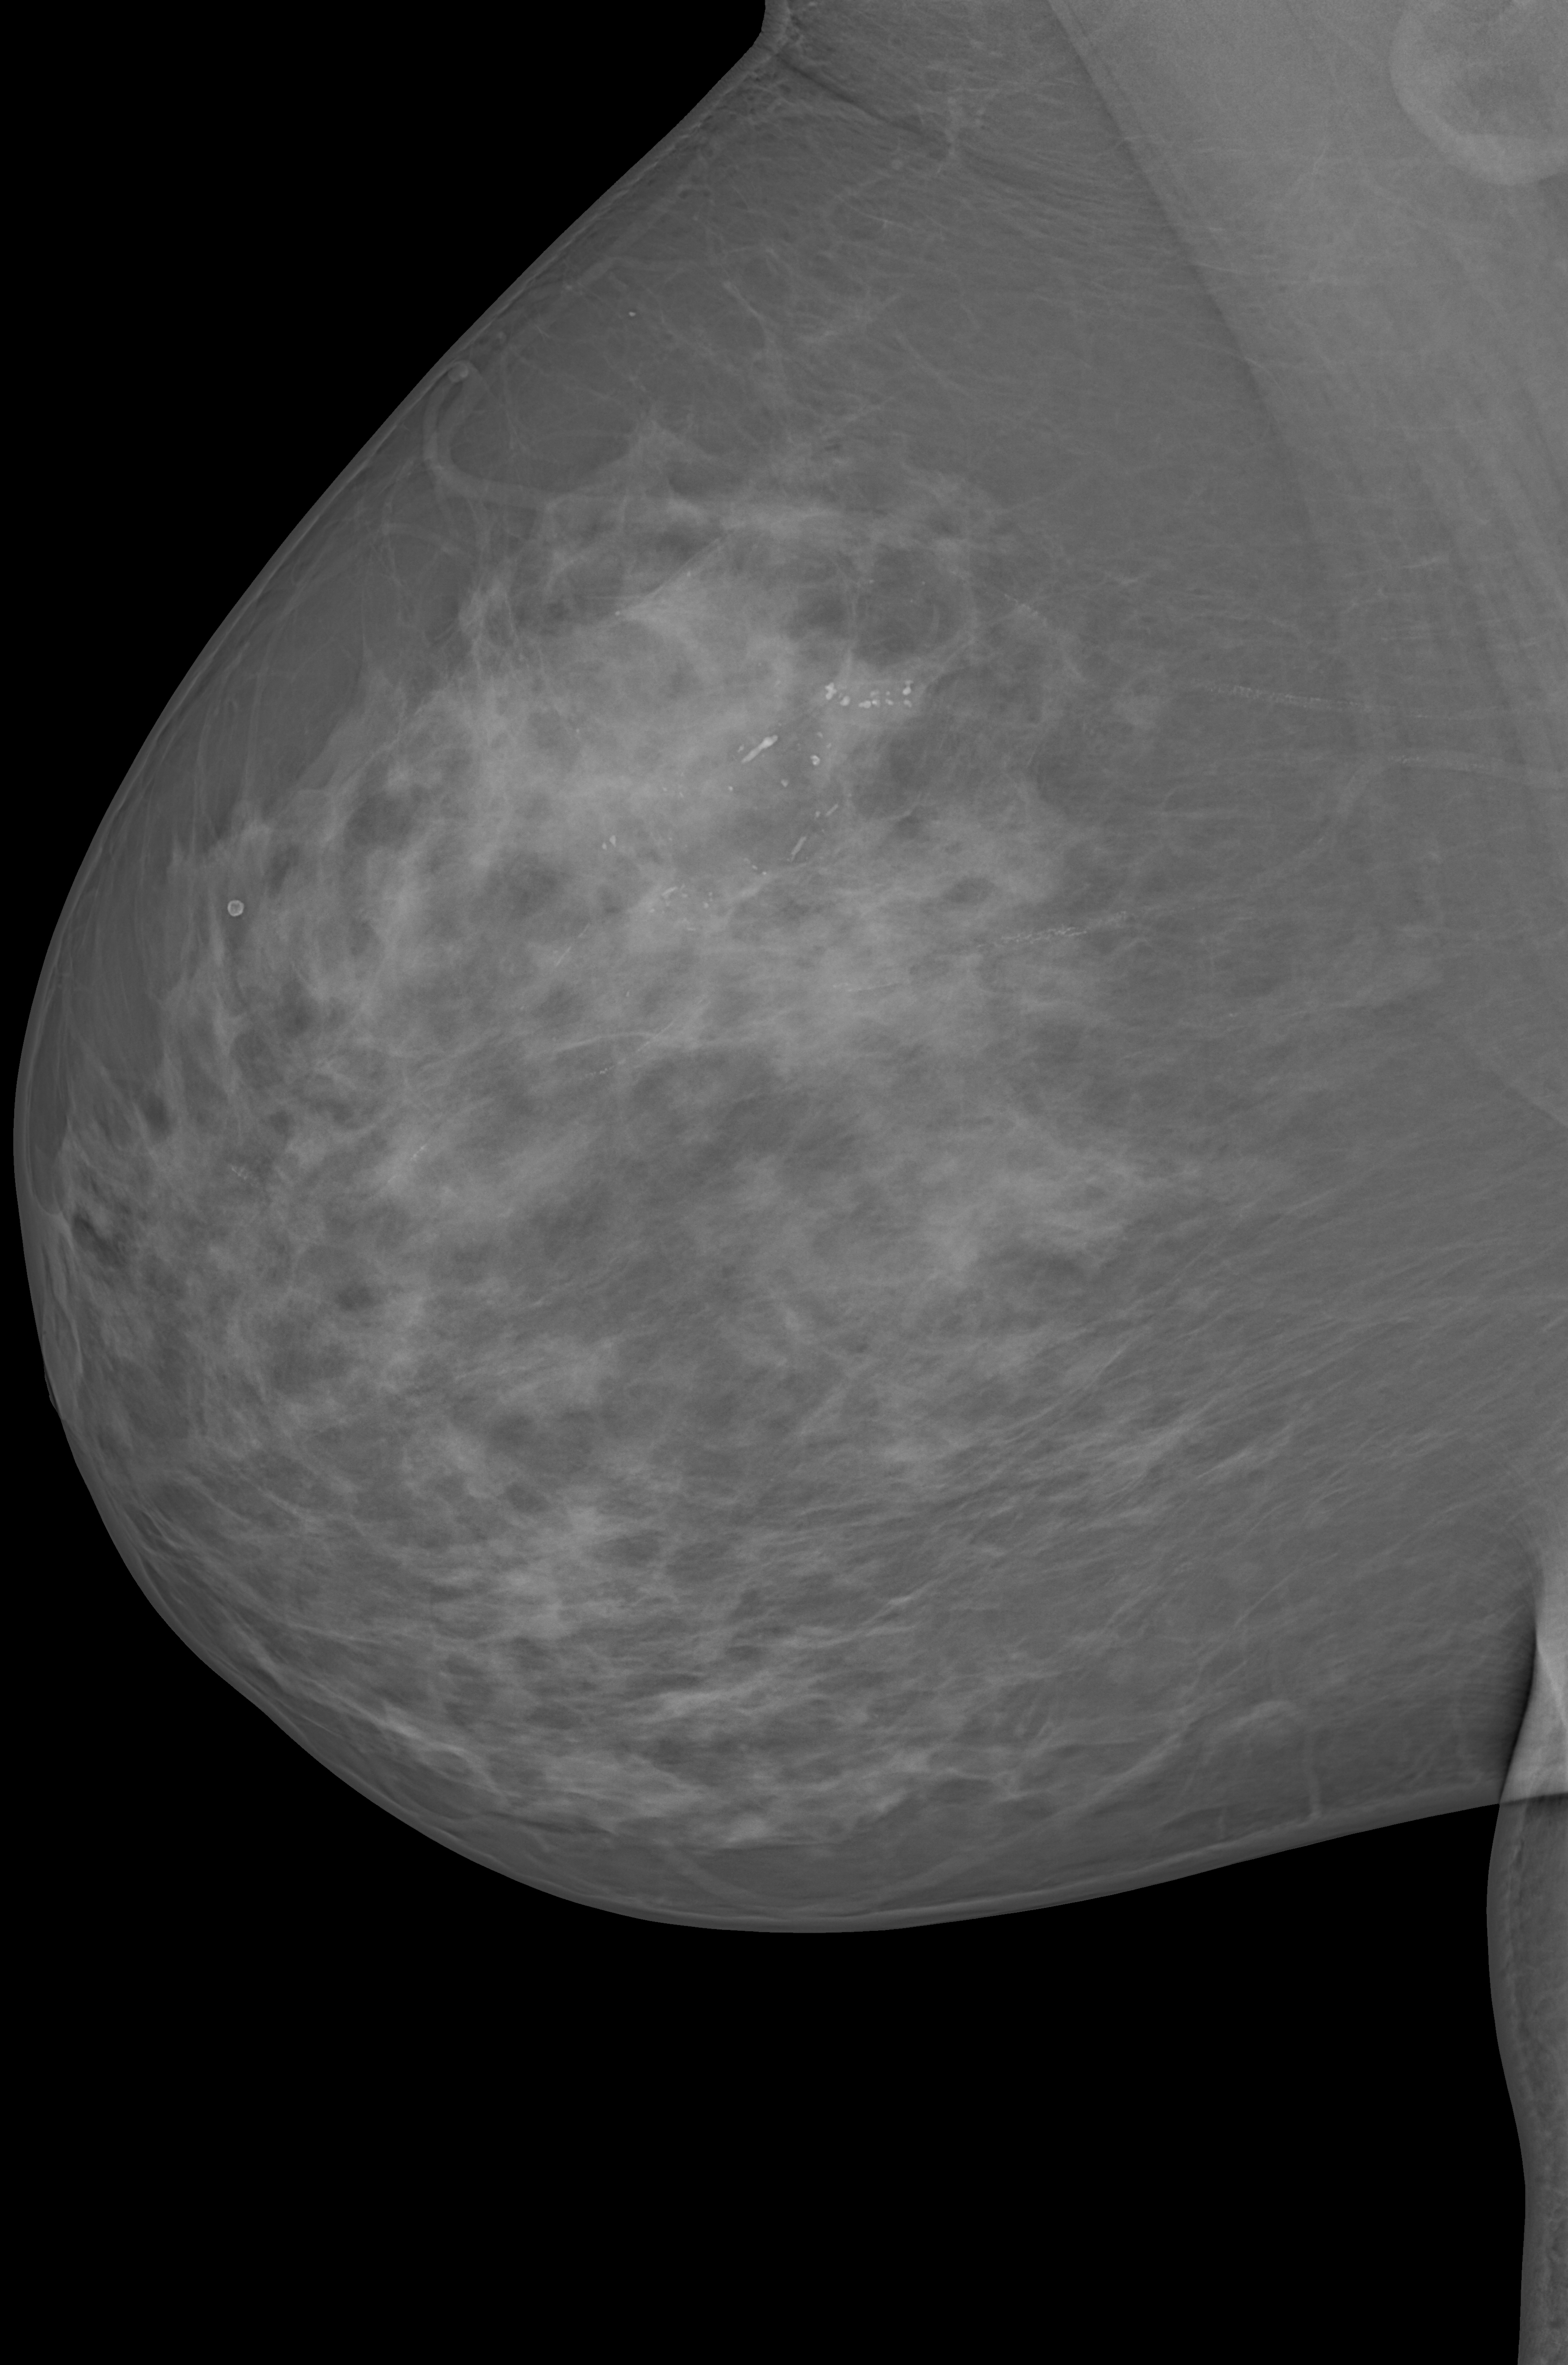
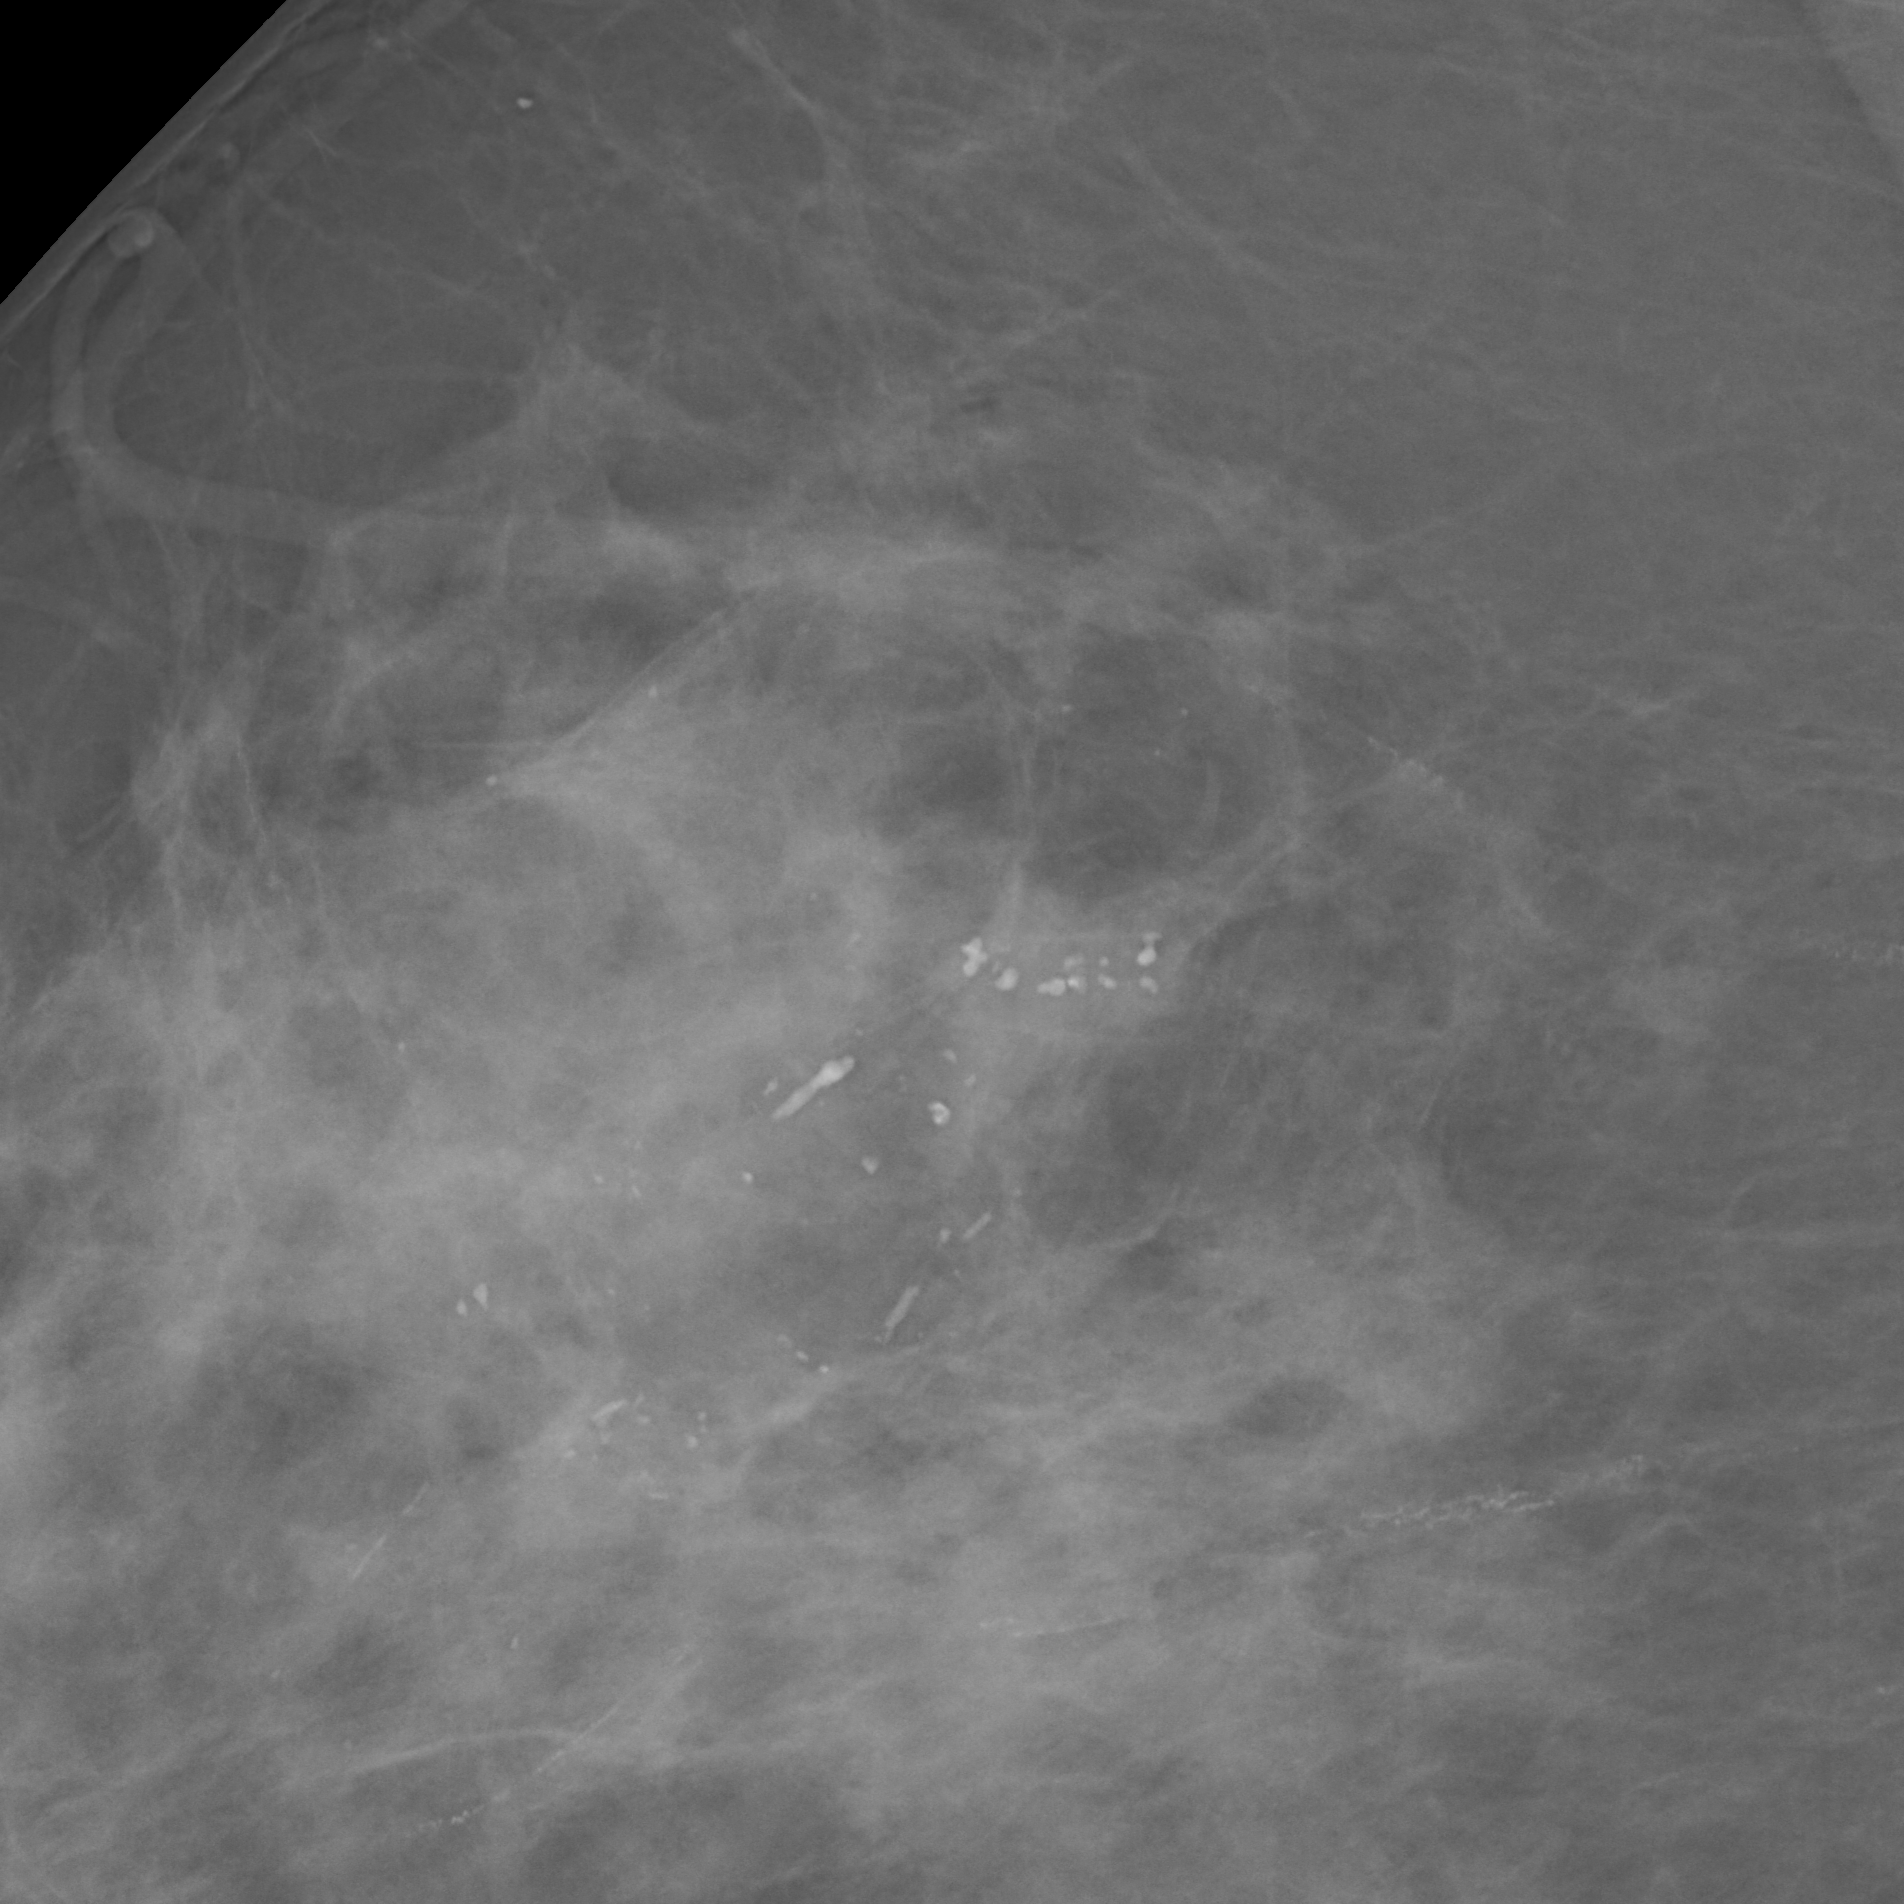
Examination: mammography. Right breast, MLO view.
The image comes from a Philips system.
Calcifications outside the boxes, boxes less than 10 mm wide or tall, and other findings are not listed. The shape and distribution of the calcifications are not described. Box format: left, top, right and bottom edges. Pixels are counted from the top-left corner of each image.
Microcalcifications are marked in image 1 (one box): (left=514, top=667, right=924, bottom=976).
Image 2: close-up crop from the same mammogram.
Within this crop (image 2) the box around the marked calcifications lies at (left=258, top=902, right=1185, bottom=1603).